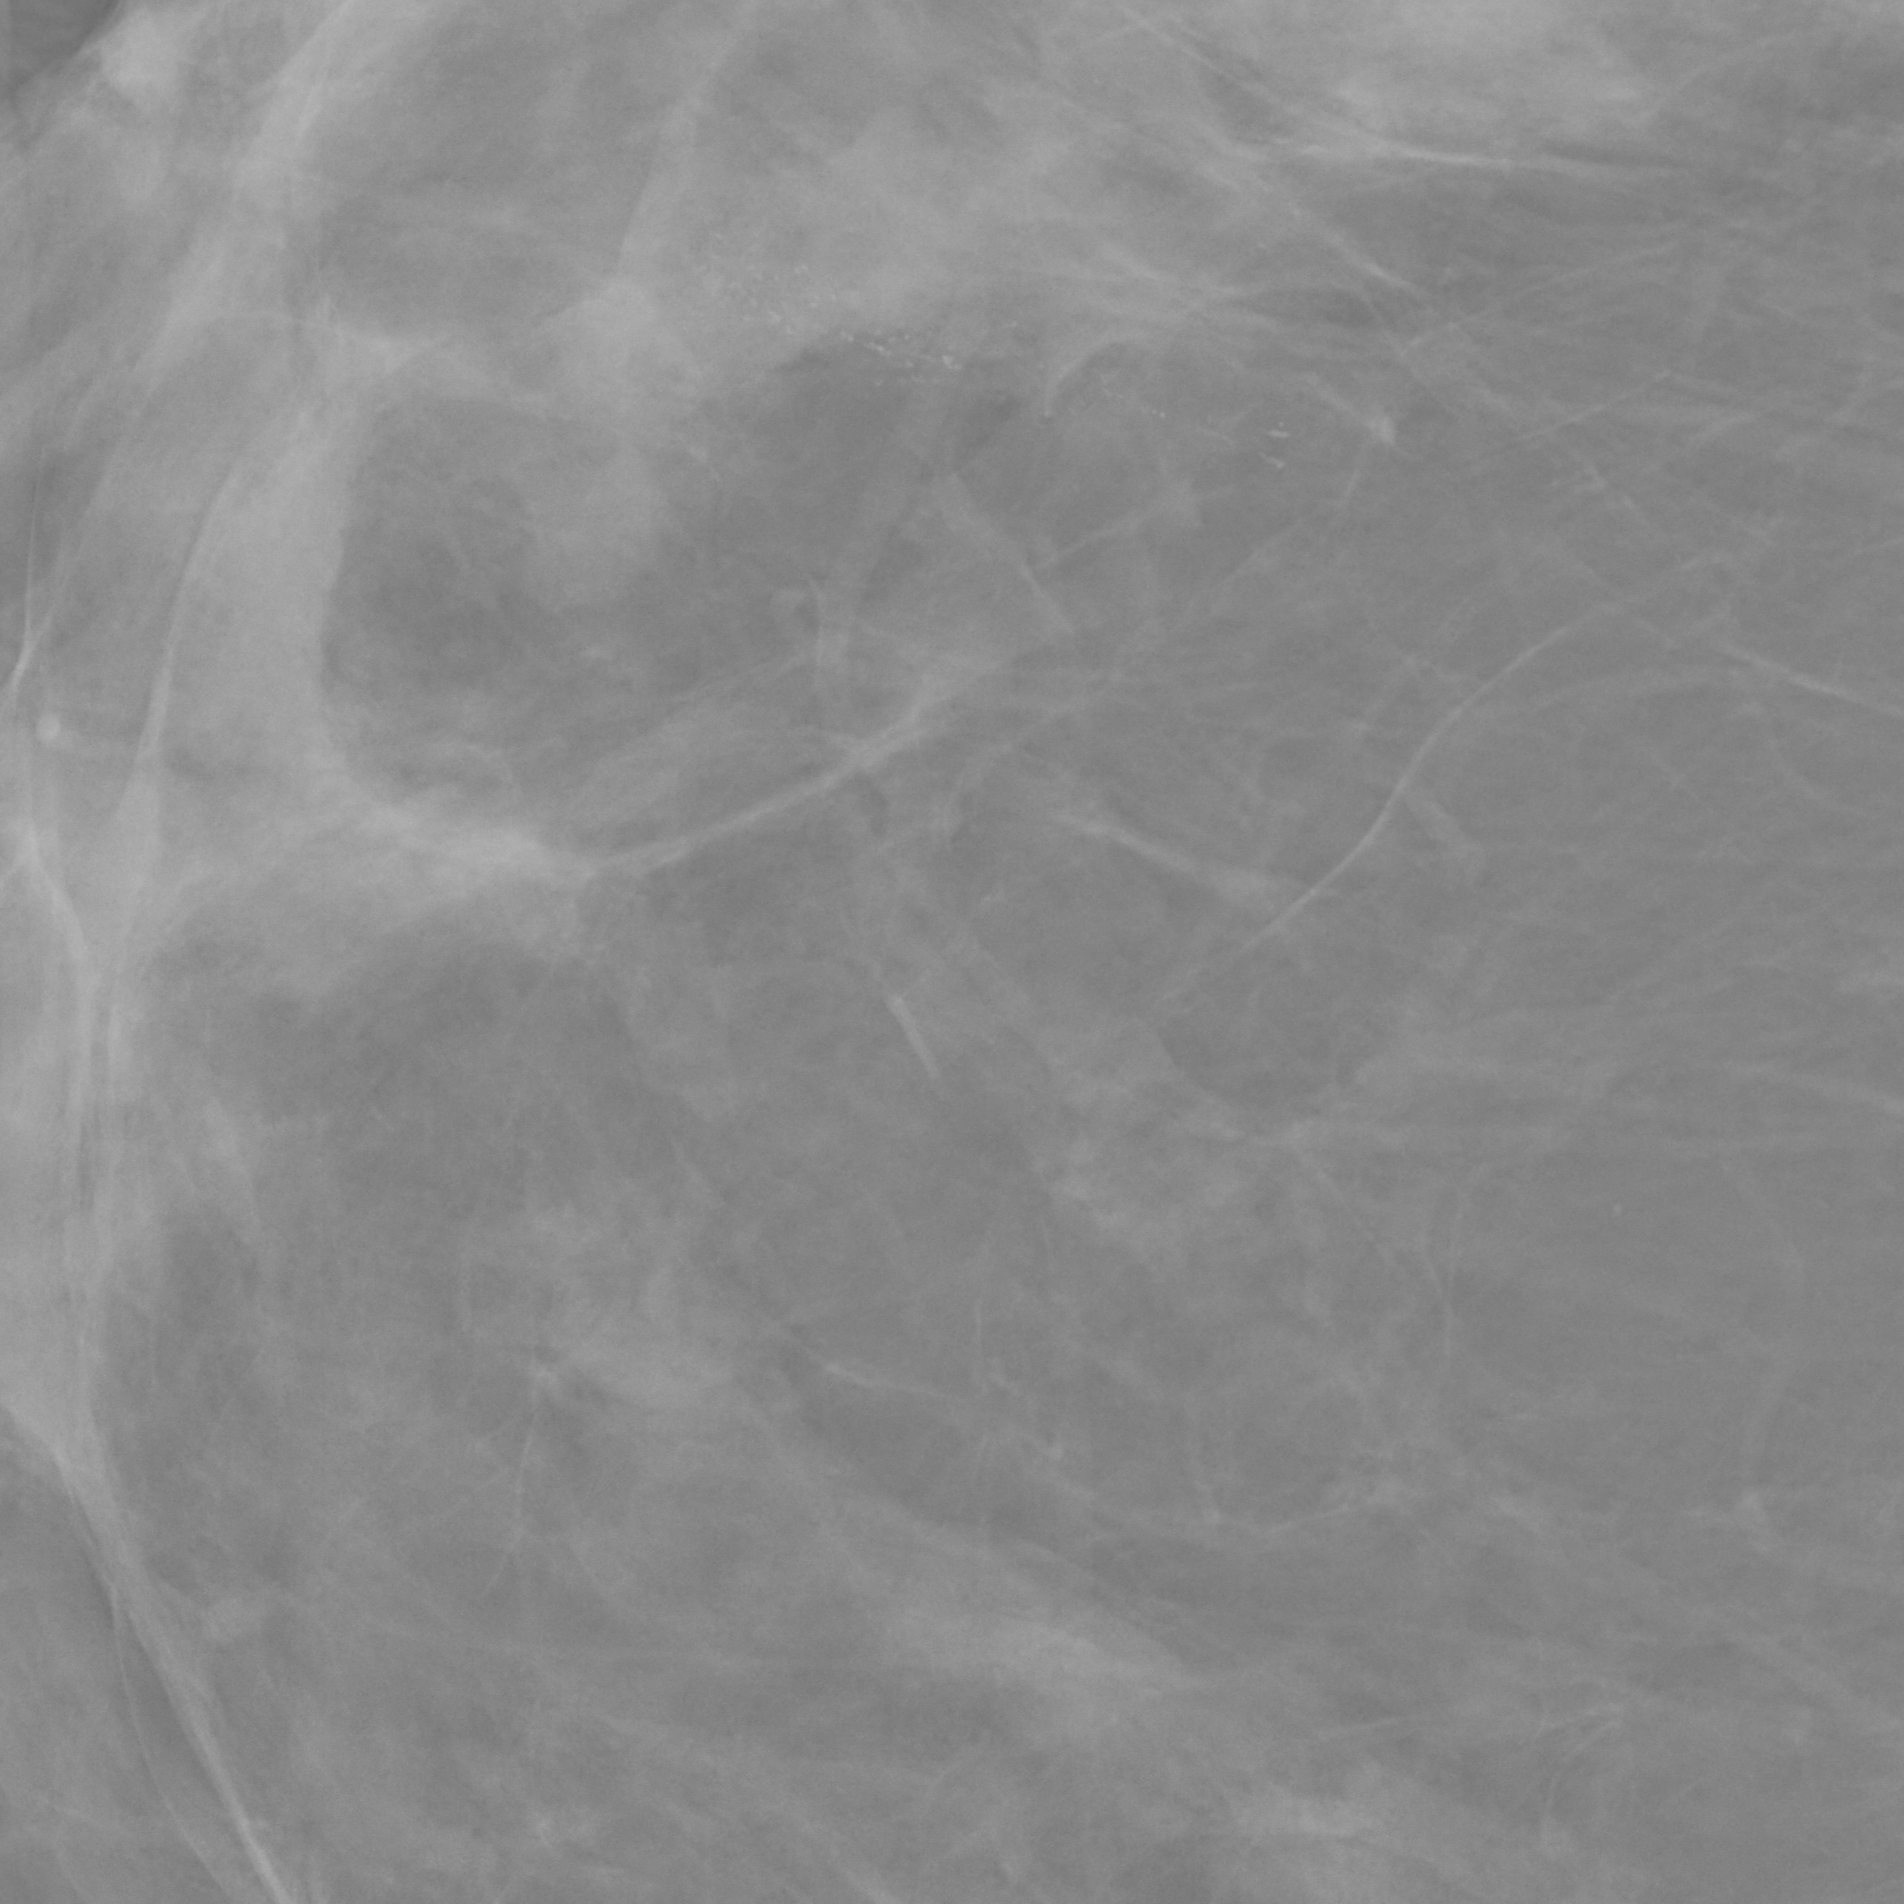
This image is cropped from a mammogram.
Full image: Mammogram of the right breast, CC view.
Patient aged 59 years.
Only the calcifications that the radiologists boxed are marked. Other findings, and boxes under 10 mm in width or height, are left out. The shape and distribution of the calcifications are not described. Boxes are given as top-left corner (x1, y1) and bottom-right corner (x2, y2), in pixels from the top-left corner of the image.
{"finding": "calcifications", "boxes": [{"x1": 659, "y1": 192, "x2": 1328, "y2": 497}]}